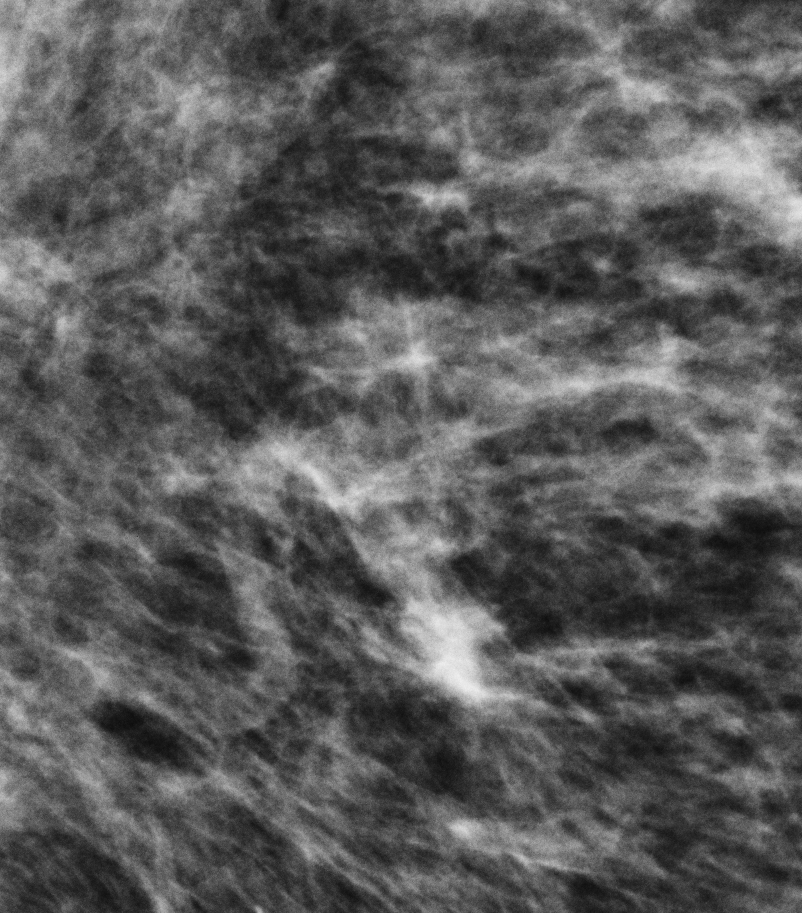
This image is cropped from a mammogram.
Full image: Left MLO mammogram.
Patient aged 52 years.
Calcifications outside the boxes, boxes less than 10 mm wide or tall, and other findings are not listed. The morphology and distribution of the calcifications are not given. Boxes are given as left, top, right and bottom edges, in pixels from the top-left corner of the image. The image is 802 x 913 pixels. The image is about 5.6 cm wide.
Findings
The radiologists marked microcalcifications: (left=346, top=583, right=586, bottom=849).
Size of the box: about 17 x 19 mm (width x height).